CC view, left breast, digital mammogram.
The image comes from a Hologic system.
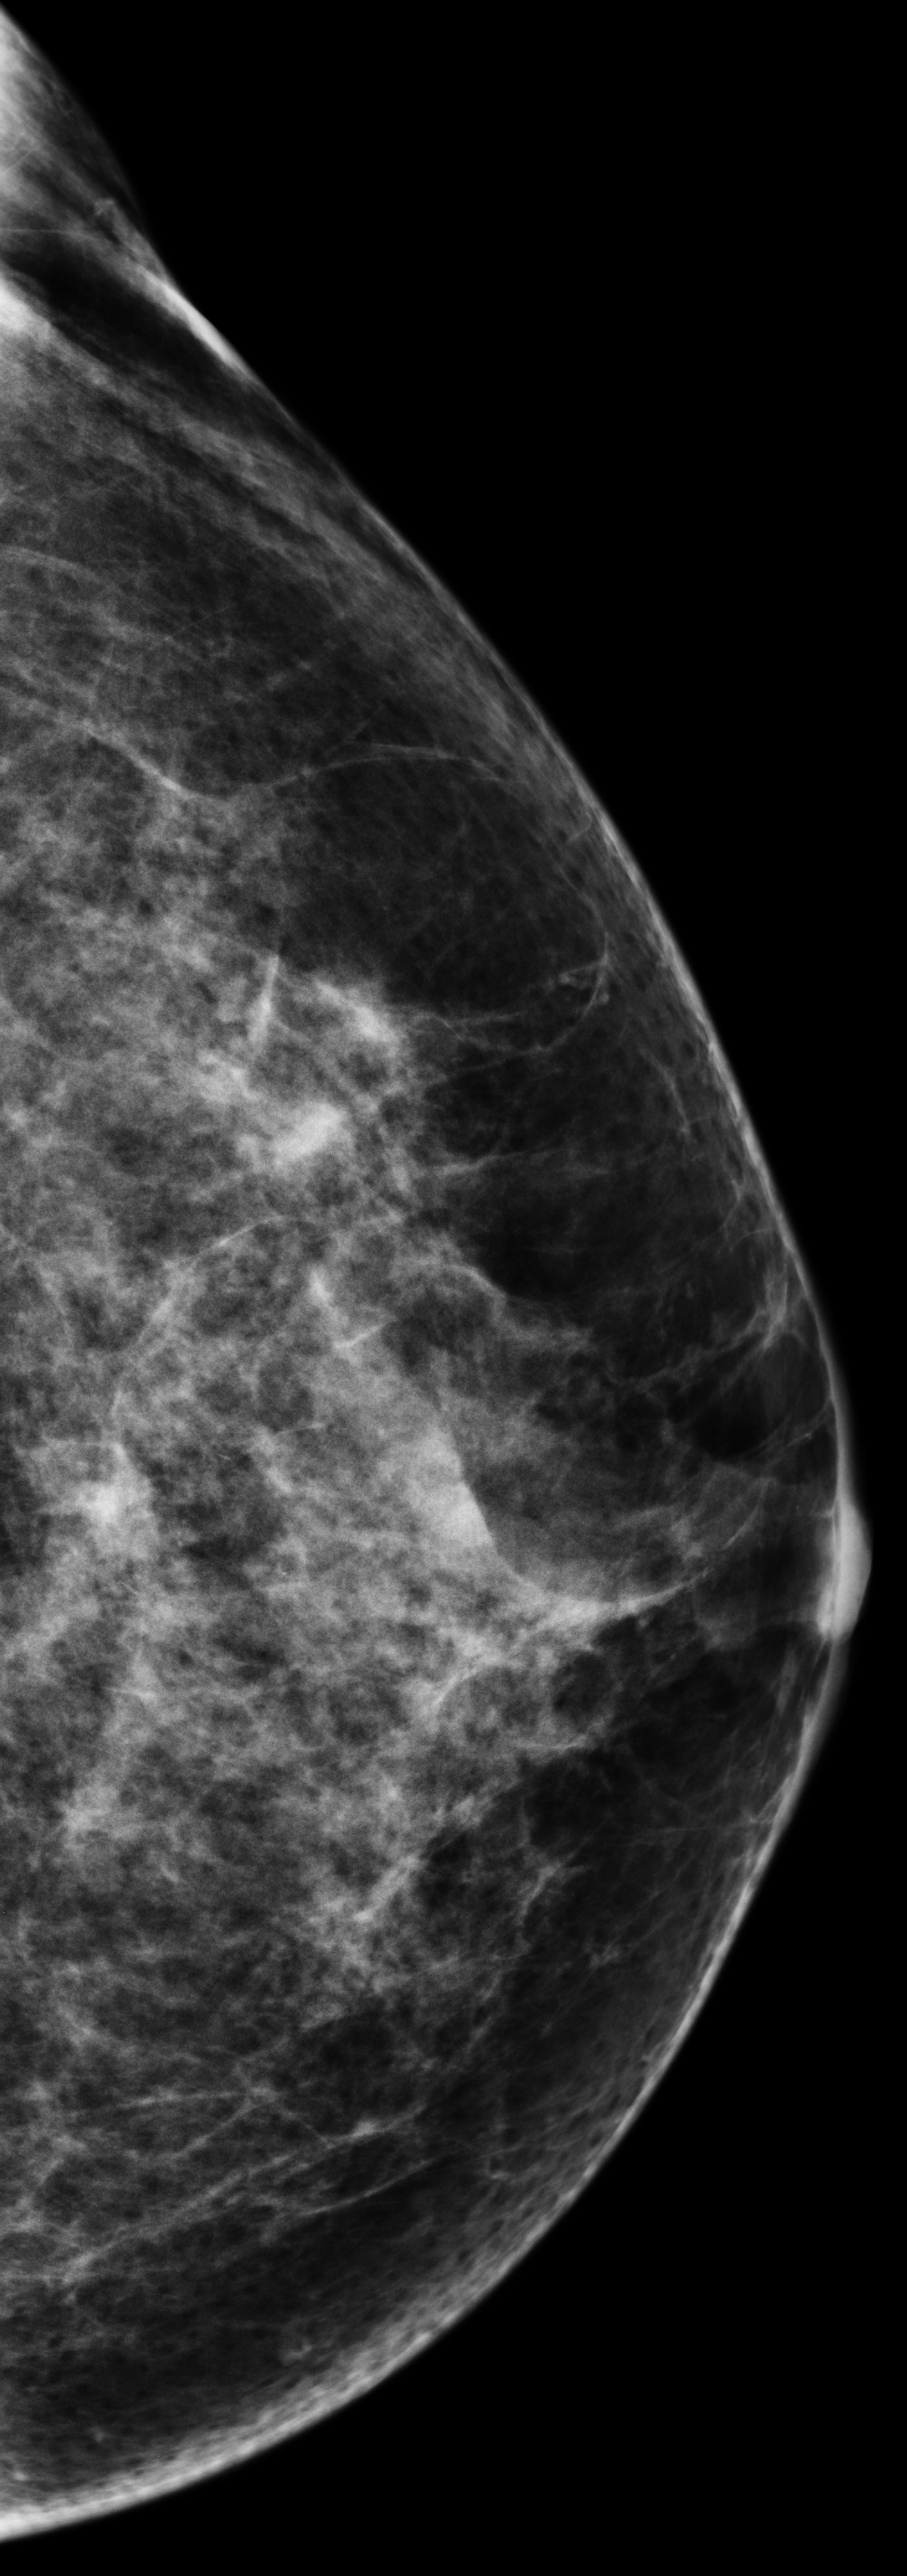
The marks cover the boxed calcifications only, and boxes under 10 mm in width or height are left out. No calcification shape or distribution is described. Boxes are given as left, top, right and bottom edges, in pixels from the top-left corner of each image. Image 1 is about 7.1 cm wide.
Marked microcalcifications in image 1: {"left": 54, "top": 1454, "right": 213, "bottom": 1612}
Box size (width x height): about 12 x 12 mm
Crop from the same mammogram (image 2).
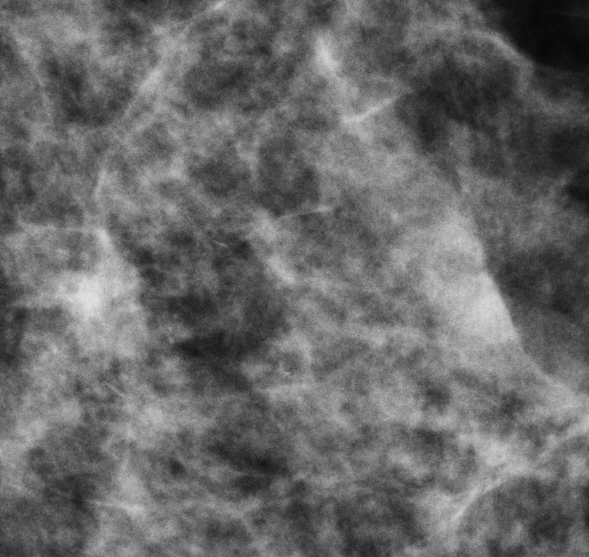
Marked microcalcifications in image 2: {"left": 31, "top": 241, "right": 208, "bottom": 416}